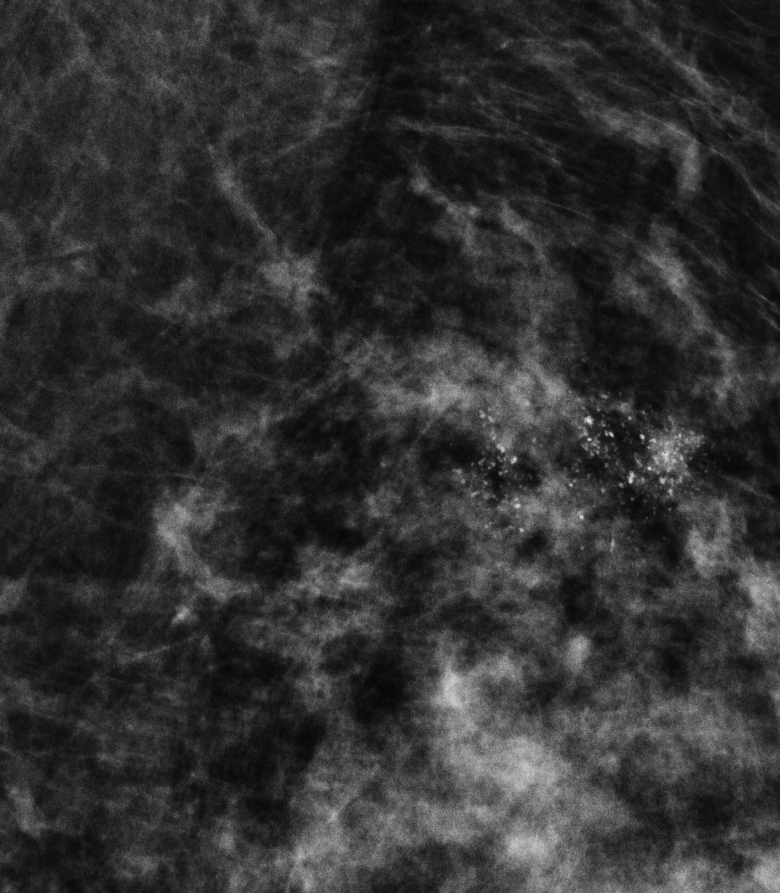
Close-up crop from a mammogram.
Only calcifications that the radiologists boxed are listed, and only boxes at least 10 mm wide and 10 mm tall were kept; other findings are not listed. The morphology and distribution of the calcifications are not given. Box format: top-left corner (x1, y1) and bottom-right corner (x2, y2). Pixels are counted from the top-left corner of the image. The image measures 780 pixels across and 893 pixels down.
Marked microcalcifications: (x1=416, y1=384, x2=745, y2=594)